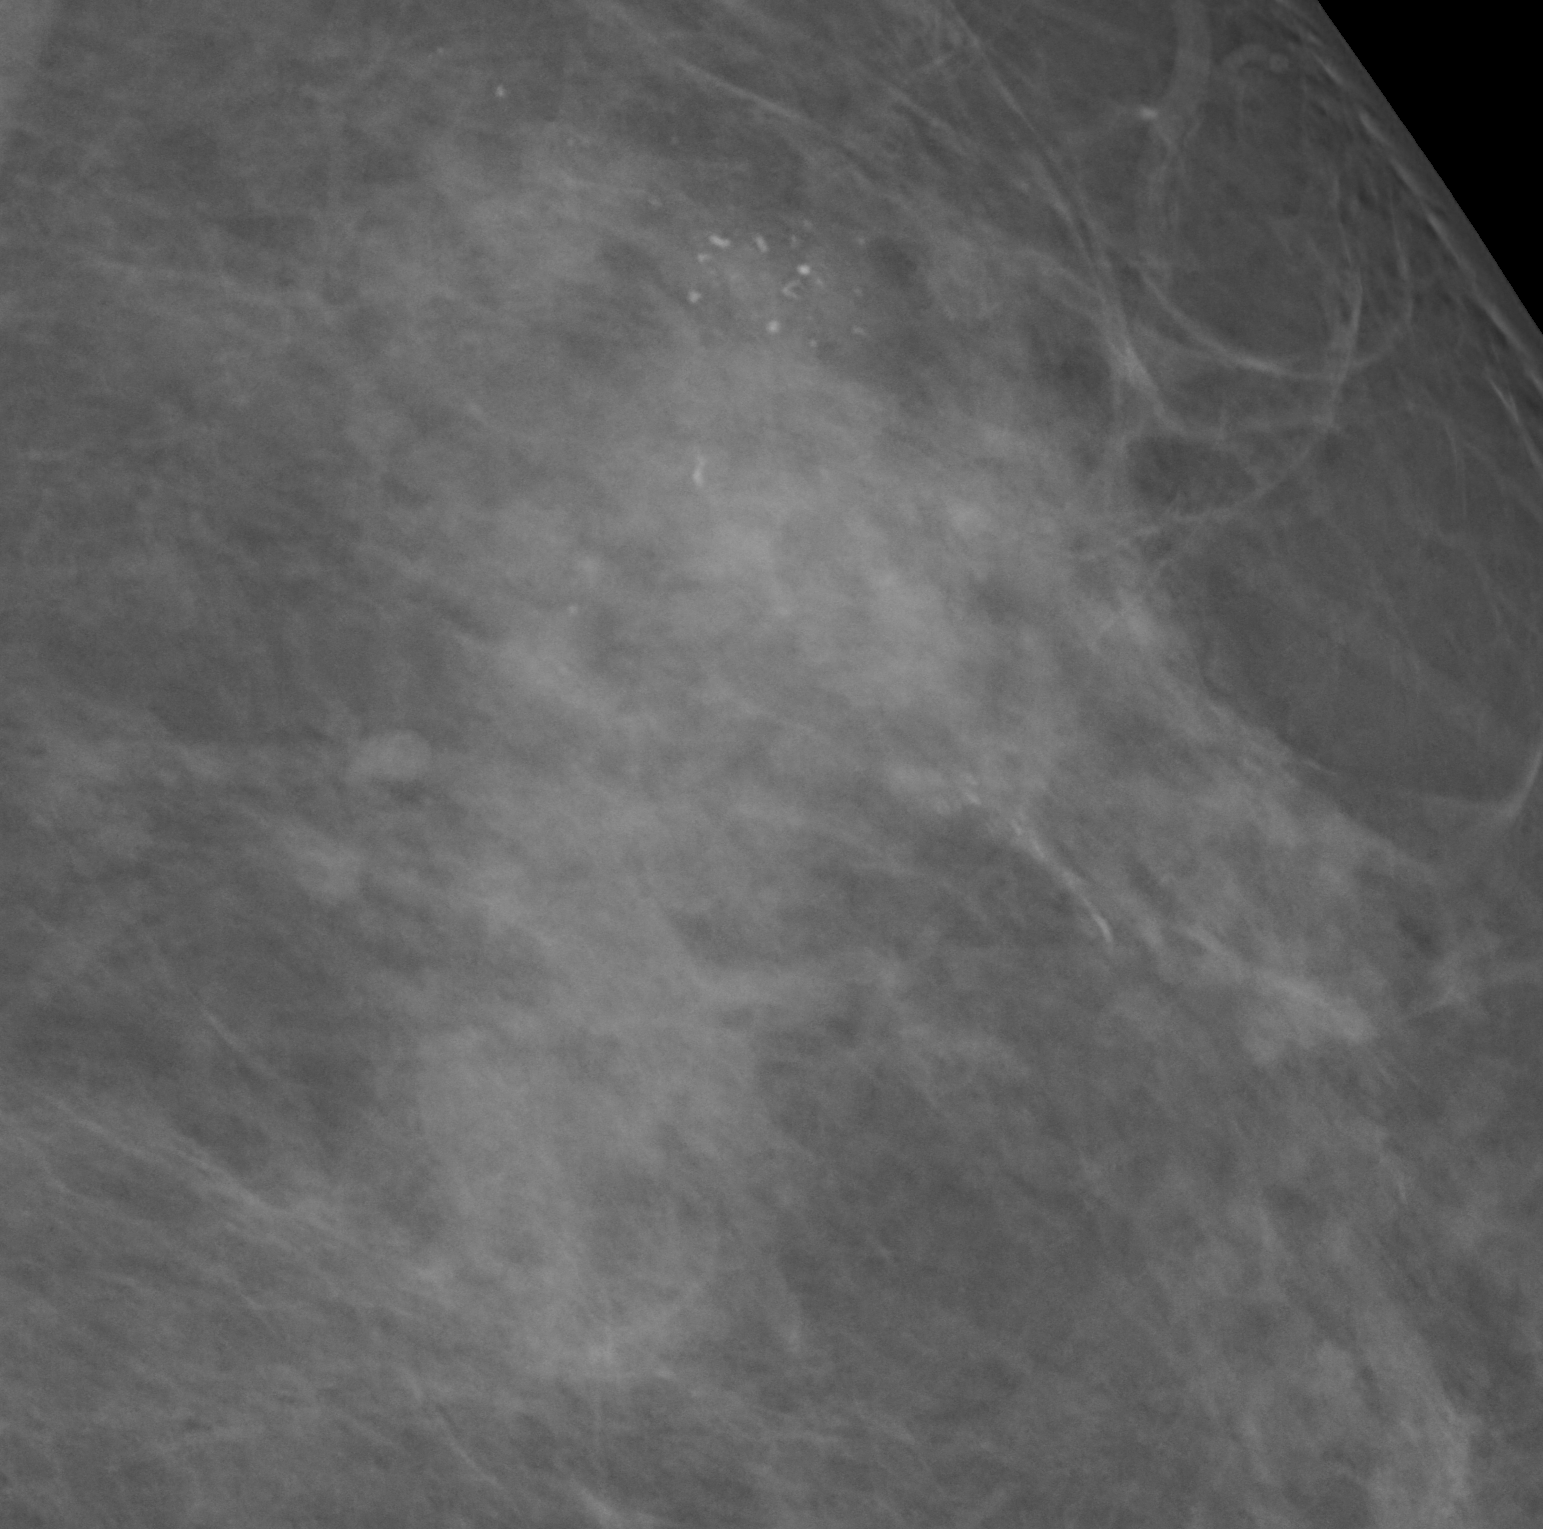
Close-up crop from a mammogram.
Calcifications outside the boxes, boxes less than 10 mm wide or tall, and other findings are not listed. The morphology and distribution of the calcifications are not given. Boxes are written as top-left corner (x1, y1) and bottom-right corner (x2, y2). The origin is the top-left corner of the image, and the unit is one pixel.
Marked calcifications: (x1=523, y1=95, x2=881, y2=515)